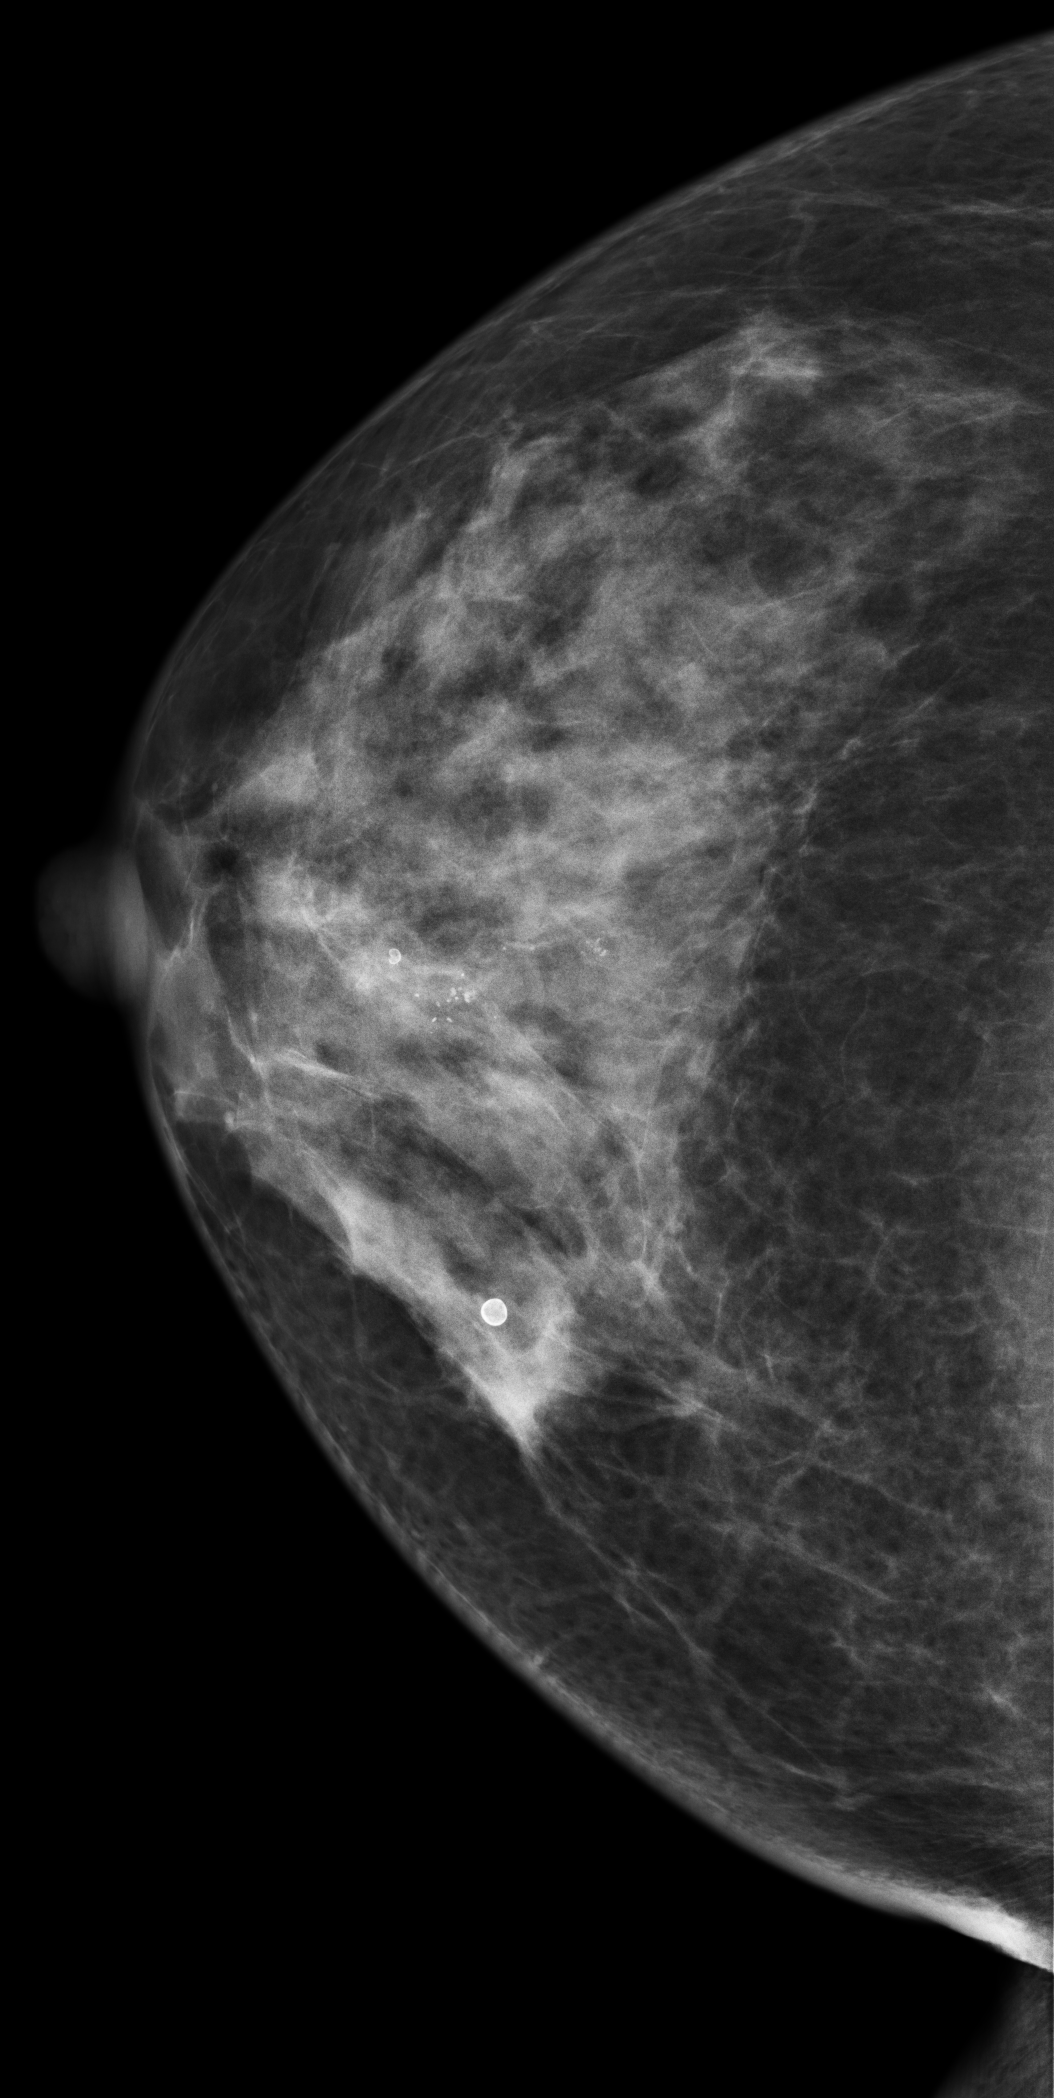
Craniocaudal view, right breast, digital mammogram.
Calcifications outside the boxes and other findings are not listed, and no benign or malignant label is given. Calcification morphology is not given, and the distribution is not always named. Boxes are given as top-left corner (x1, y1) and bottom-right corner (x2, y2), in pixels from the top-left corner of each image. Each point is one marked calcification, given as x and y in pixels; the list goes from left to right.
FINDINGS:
Marked in image 1: microcalcifications, at {"x1": 403, "y1": 929, "x2": 620, "y2": 1040}.
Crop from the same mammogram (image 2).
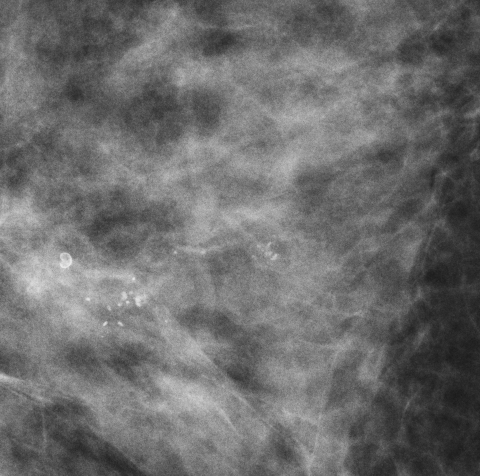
Within this crop (image 2) the box around the marked calcifications lies at {"x1": 74, "y1": 233, "x2": 291, "y2": 344}.
The radiologists marked 17 calcifications individually in image 2, at {"x": 88, "y": 299}, {"x": 102, "y": 336}, {"x": 105, "y": 323}, {"x": 109, "y": 308}, {"x": 119, "y": 304}, {"x": 120, "y": 323}, {"x": 124, "y": 295}, {"x": 127, "y": 302}, {"x": 131, "y": 292}, {"x": 133, "y": 278}, {"x": 137, "y": 299}, {"x": 166, "y": 321}, {"x": 175, "y": 252}, {"x": 258, "y": 246}, {"x": 266, "y": 253}, {"x": 268, "y": 244}, {"x": 275, "y": 256}.